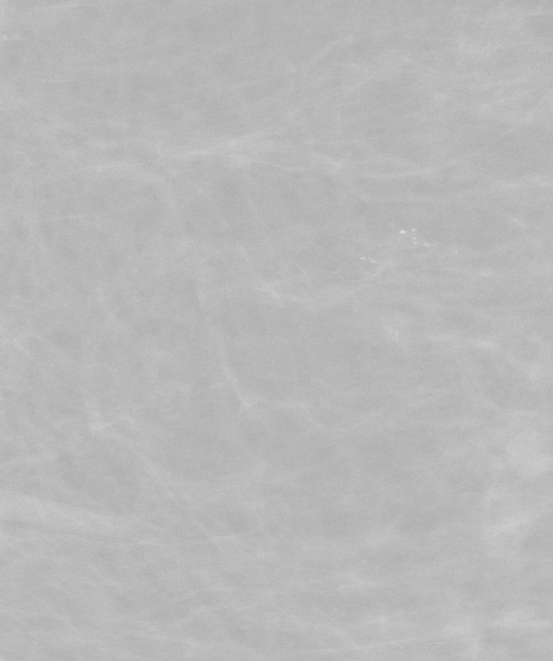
Cropped detail of a digital mammogram.
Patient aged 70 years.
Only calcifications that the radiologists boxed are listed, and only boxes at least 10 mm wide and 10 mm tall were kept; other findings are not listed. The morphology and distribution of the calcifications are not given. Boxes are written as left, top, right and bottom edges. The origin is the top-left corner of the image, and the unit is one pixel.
Marked microcalcifications: {"left": 328, "top": 160, "right": 483, "bottom": 347}